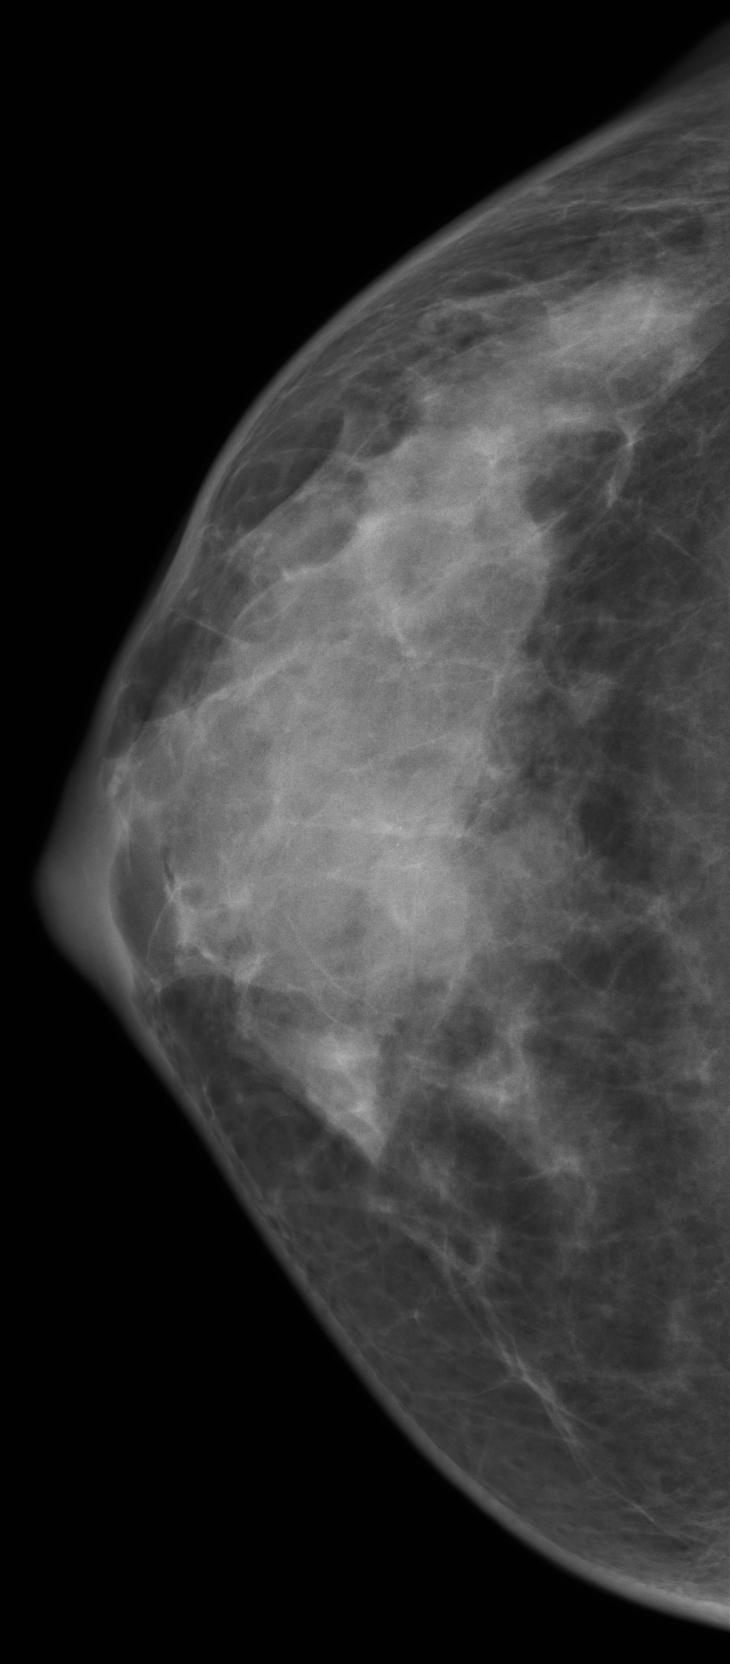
Right craniocaudal (CC) mammogram.
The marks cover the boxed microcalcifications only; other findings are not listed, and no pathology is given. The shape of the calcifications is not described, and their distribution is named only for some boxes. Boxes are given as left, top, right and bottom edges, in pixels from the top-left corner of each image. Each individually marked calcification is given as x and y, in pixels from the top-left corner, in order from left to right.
{"image": 1, "finding": "microcalcifications", "boxes": [{"left": 357, "top": 795, "right": 496, "bottom": 939}]}
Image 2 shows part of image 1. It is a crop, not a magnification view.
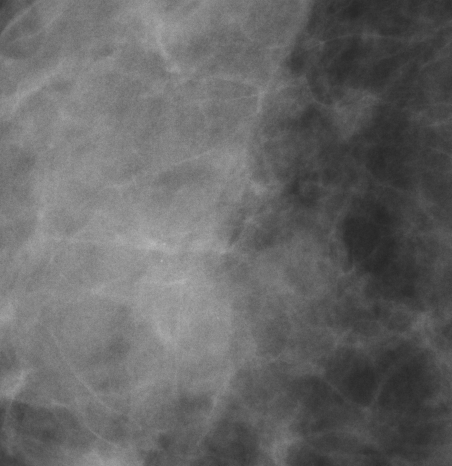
{"image": 2, "finding": "microcalcifications", "boxes": [{"left": 121, "top": 211, "right": 260, "bottom": 355}], "calcification_count": 4, "calcifications": [{"x": 161, "y": 260}, {"x": 162, "y": 235}, {"x": 164, "y": 244}, {"x": 218, "y": 318}]}